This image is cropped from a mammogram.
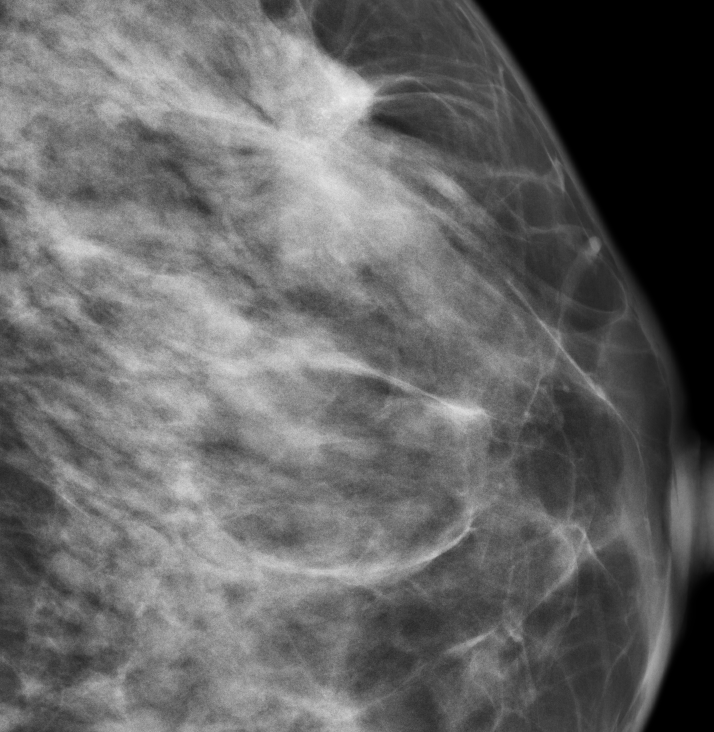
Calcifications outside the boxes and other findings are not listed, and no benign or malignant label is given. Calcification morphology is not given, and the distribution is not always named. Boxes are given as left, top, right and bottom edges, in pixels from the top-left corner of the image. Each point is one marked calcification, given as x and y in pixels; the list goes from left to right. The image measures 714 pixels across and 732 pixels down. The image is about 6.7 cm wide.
In the image, one box marks microcalcifications, at {"left": 295, "top": 63, "right": 382, "bottom": 145}.
Size of the box: about 8 x 8 mm (width x height).
The radiologists marked 5 calcifications individually, at {"x": 325, "y": 110}, {"x": 329, "y": 118}, {"x": 344, "y": 98}, {"x": 344, "y": 120}, {"x": 355, "y": 111}.